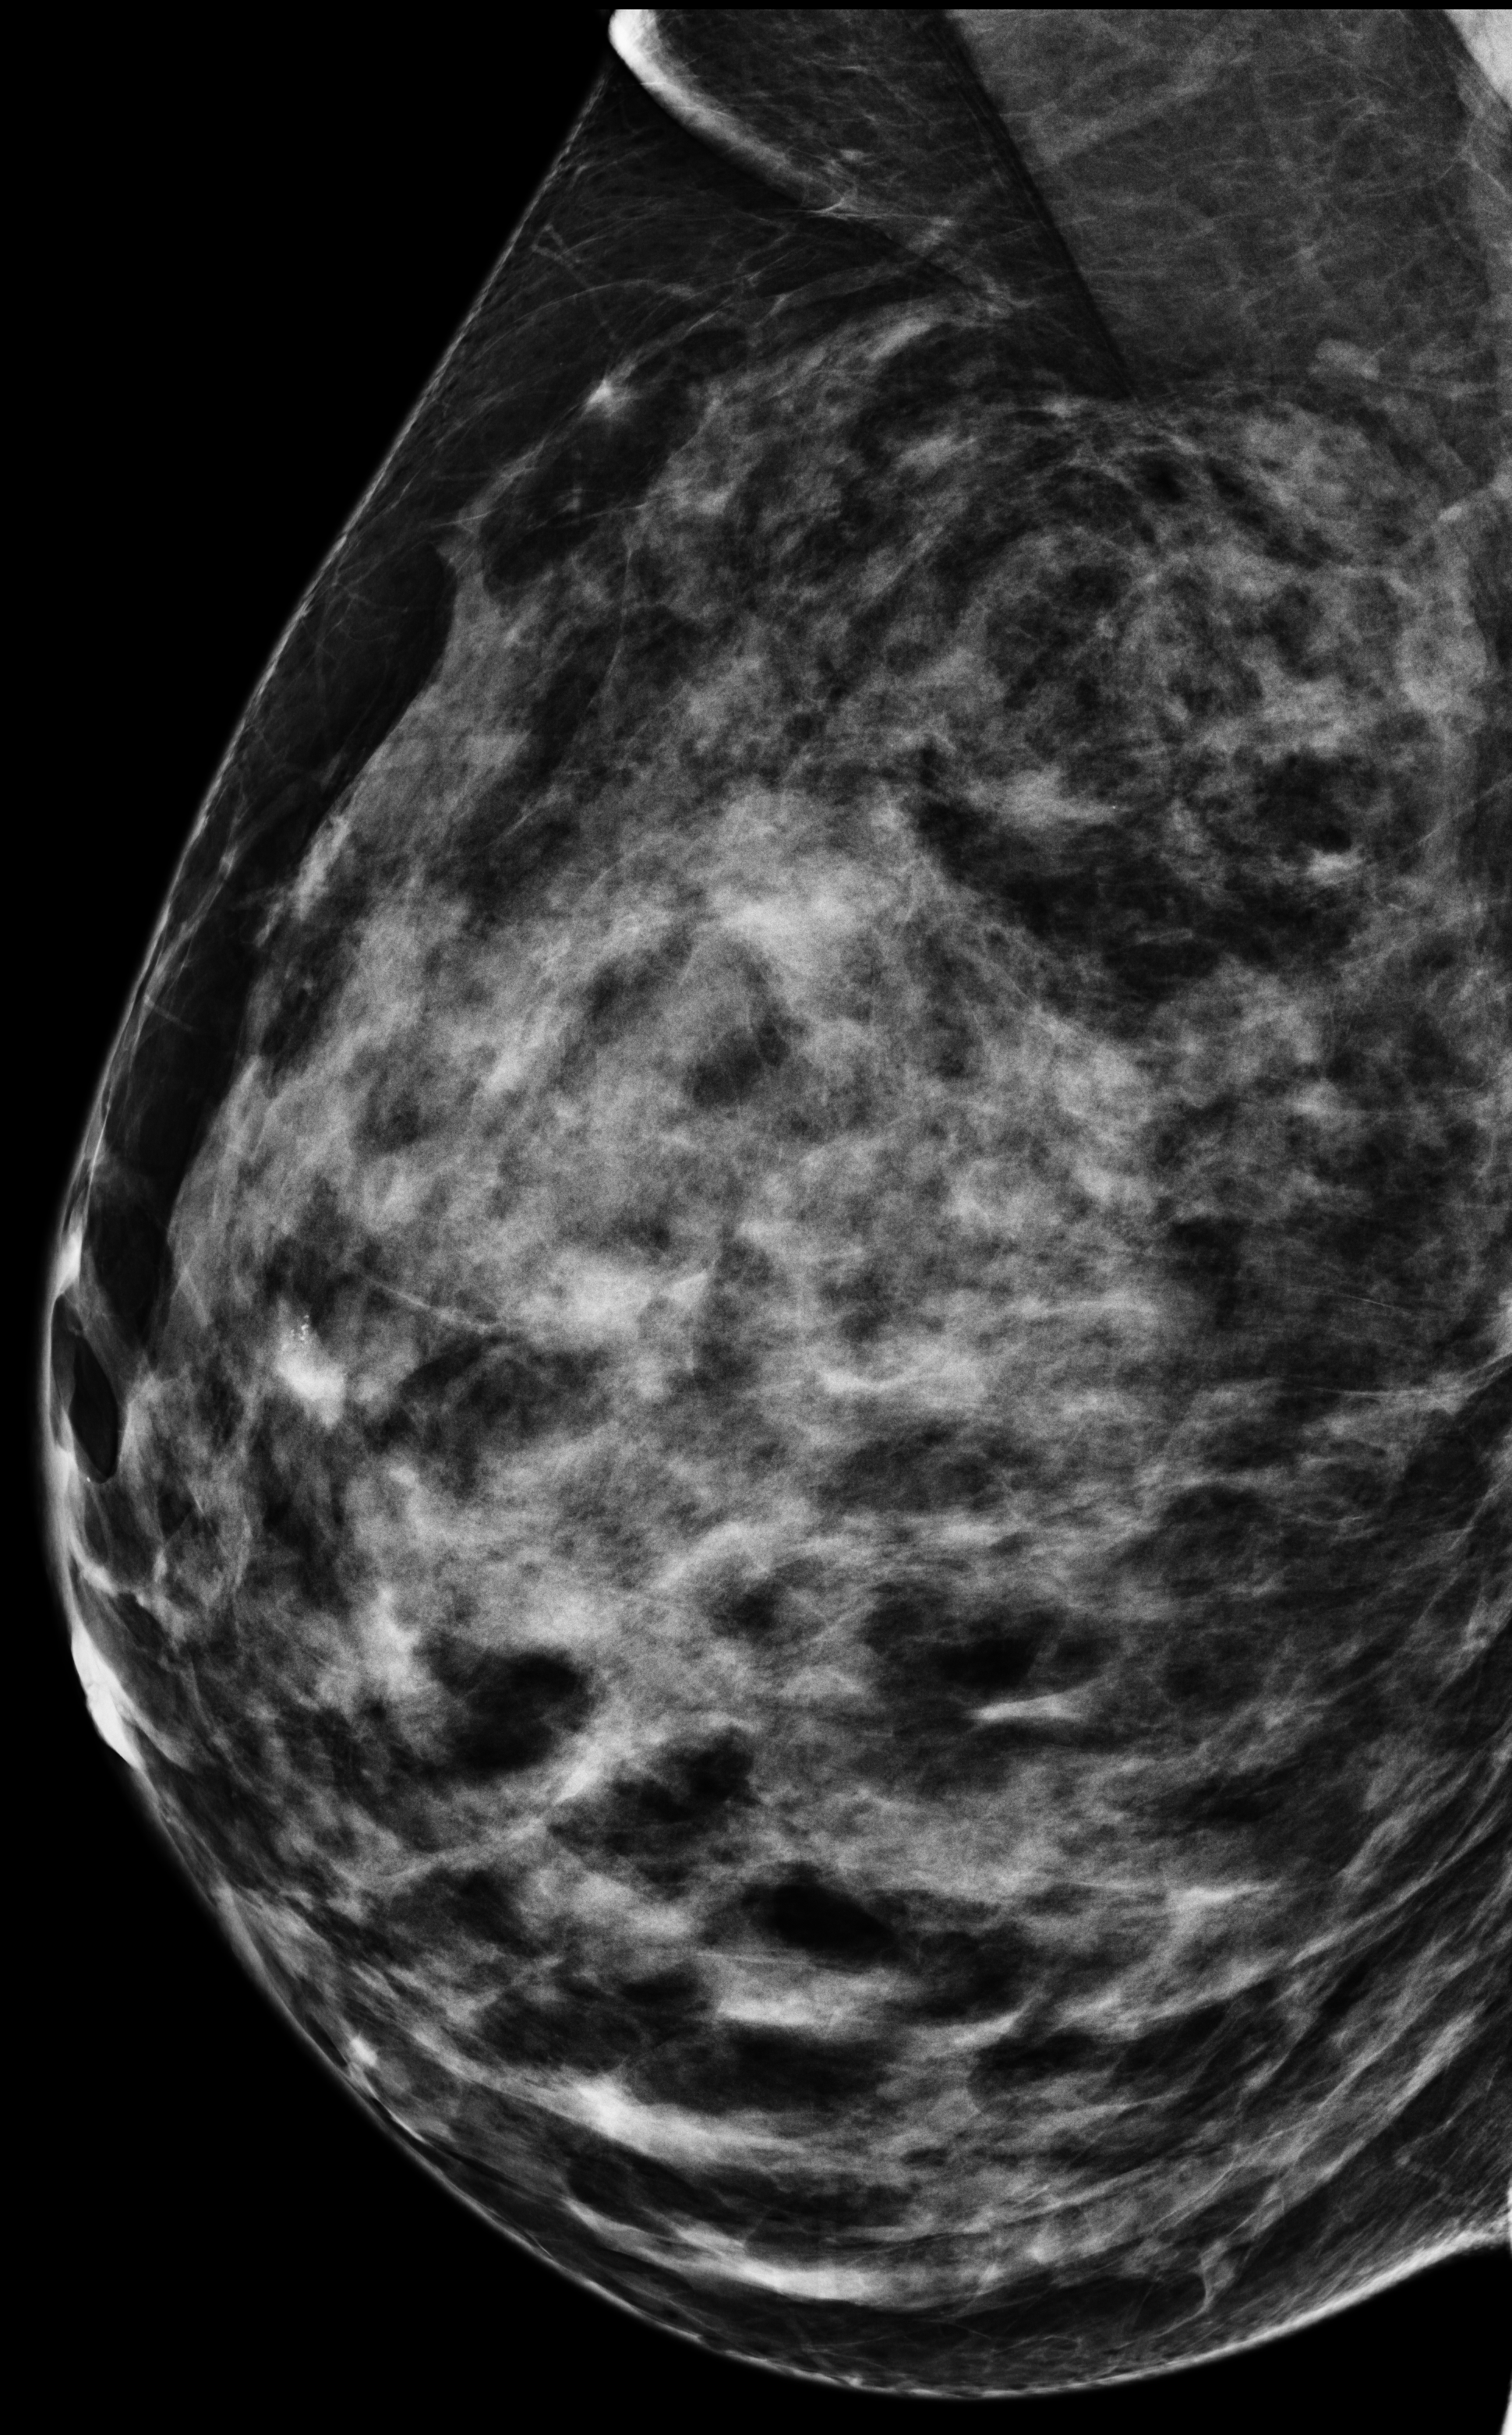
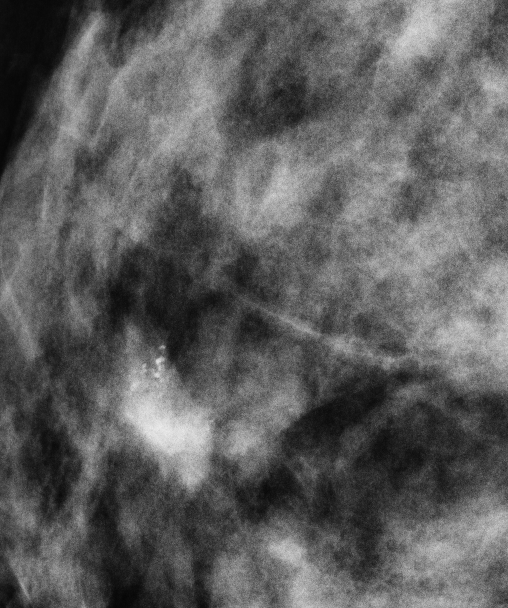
Mediolateral oblique (MLO) view, right breast, digital mammogram.
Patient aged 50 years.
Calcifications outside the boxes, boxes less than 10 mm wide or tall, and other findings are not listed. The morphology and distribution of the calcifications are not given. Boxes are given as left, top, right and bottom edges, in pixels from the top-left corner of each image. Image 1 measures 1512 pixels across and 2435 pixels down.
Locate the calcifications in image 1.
In image 1, one box marks microcalcifications, at {"left": 236, "top": 1273, "right": 369, "bottom": 1428}.
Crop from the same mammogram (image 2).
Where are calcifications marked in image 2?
In image 2, one box marks microcalcifications, at {"left": 72, "top": 291, "right": 242, "bottom": 490}.